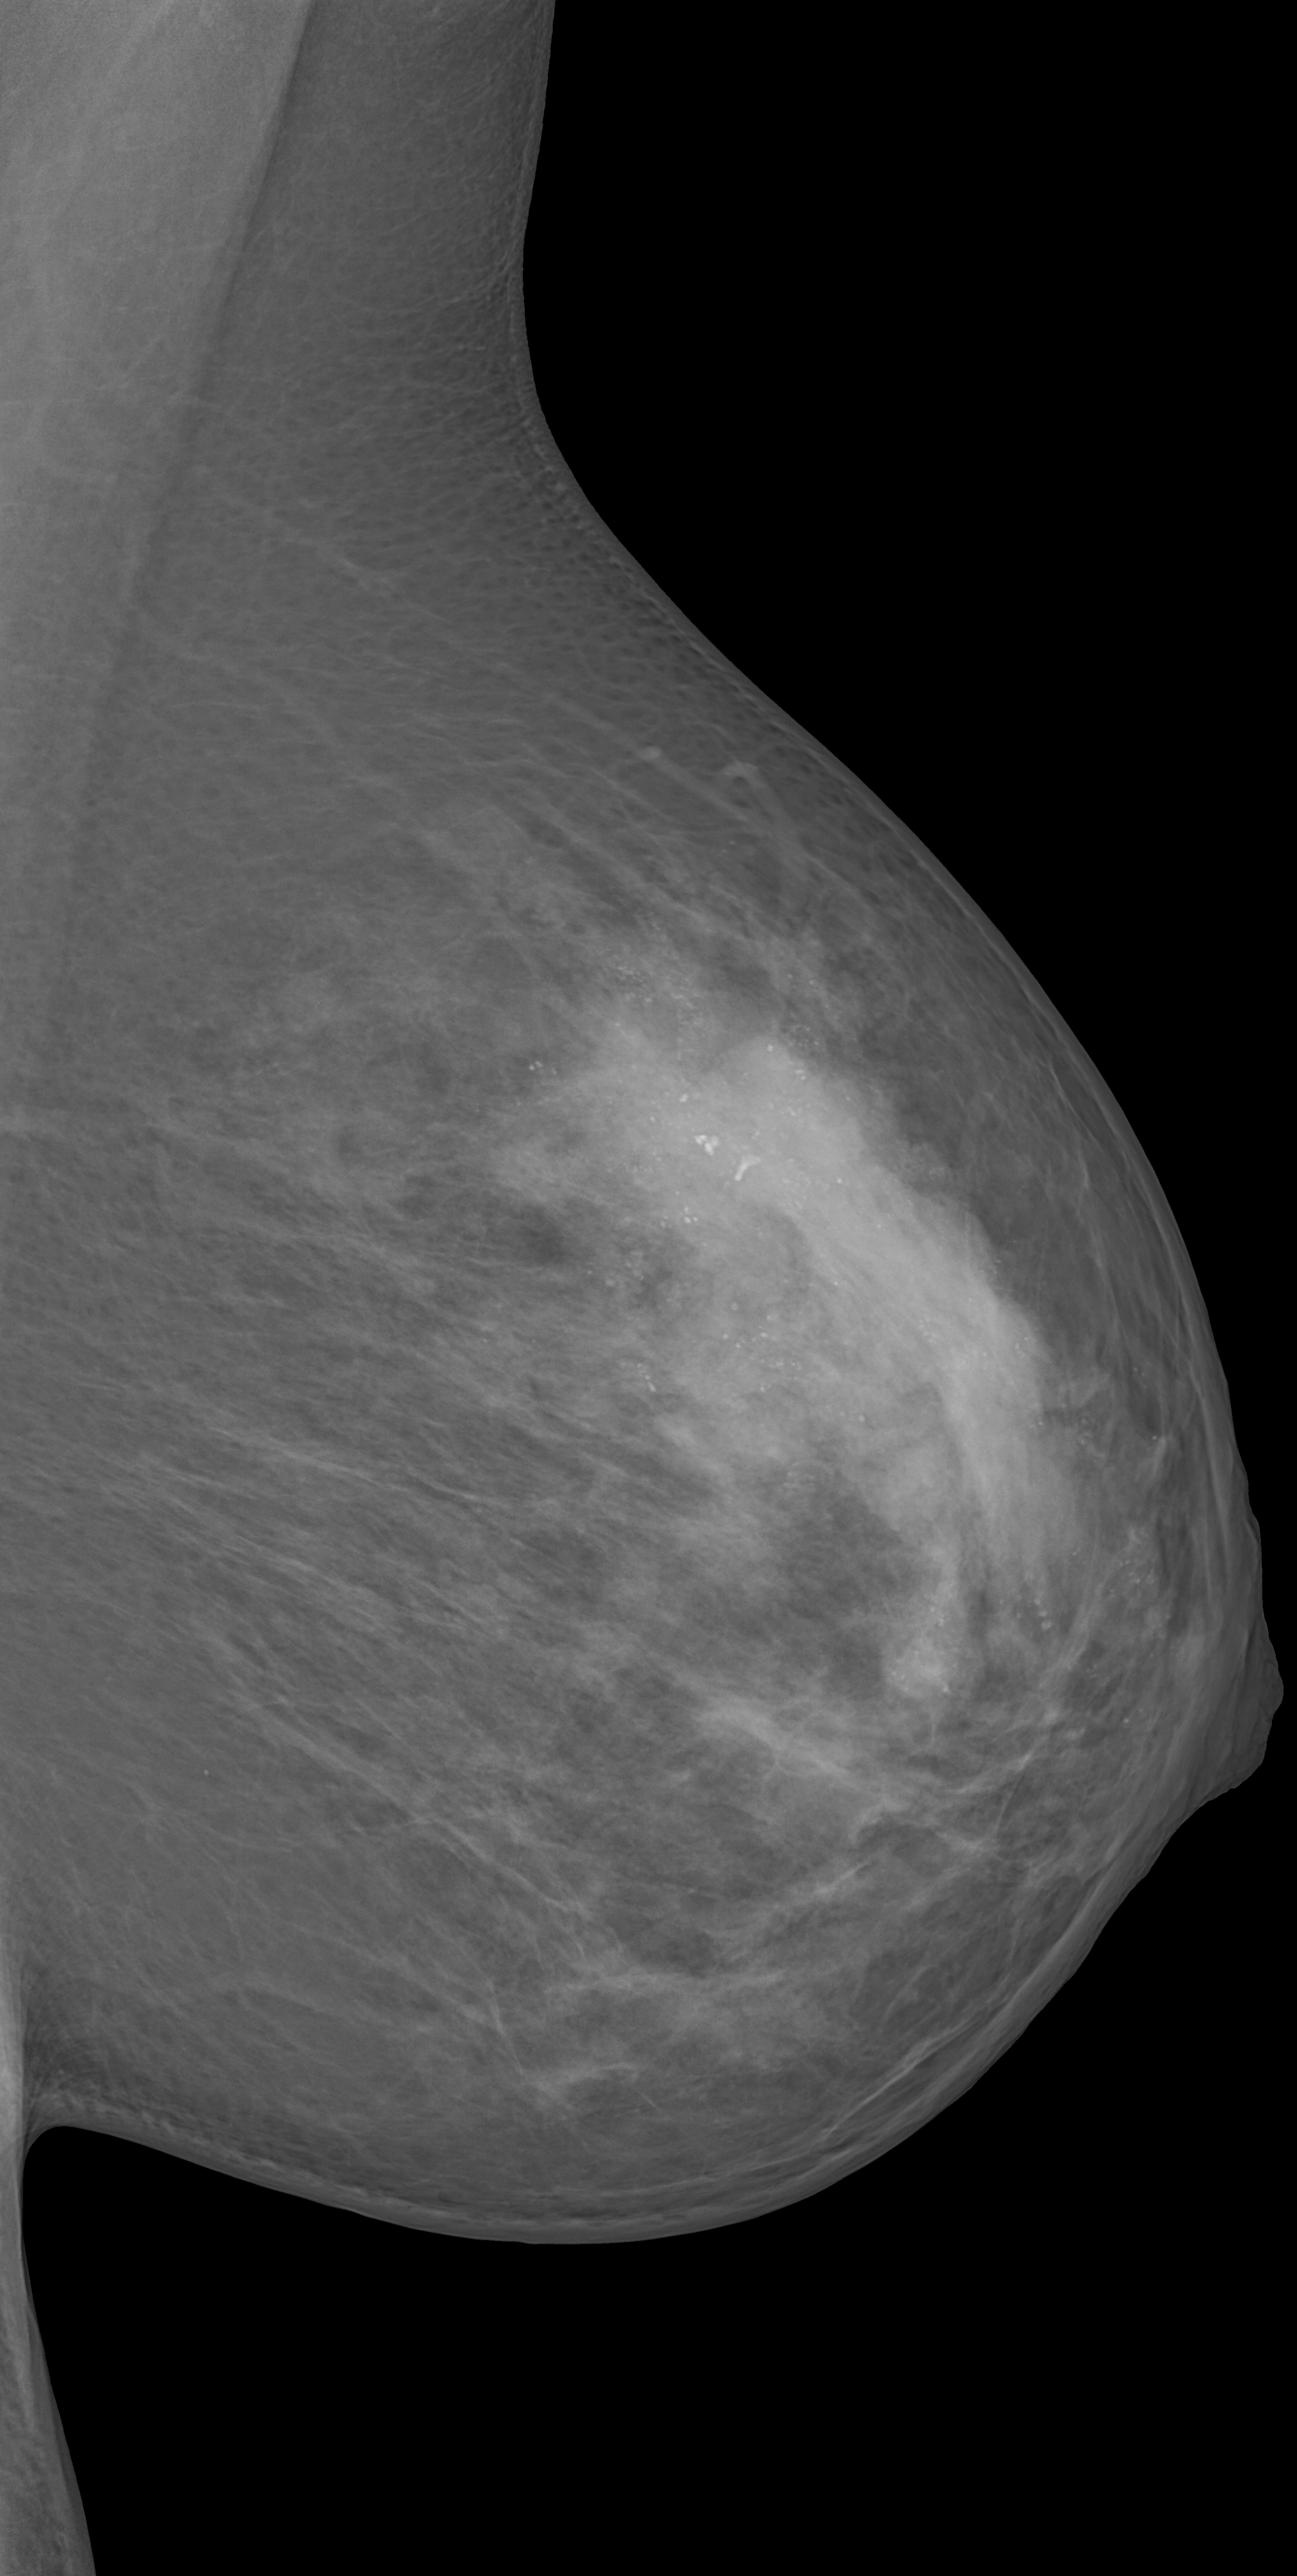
Mediolateral oblique (MLO) view, left breast, digital mammogram.
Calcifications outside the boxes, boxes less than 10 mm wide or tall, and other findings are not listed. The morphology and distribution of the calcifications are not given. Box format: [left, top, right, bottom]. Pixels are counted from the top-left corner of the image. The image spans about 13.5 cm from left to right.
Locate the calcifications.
Microcalcifications are marked (one box): [409, 933, 1161, 1747].
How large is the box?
Size of the box: about 78 x 85 mm (width x height).